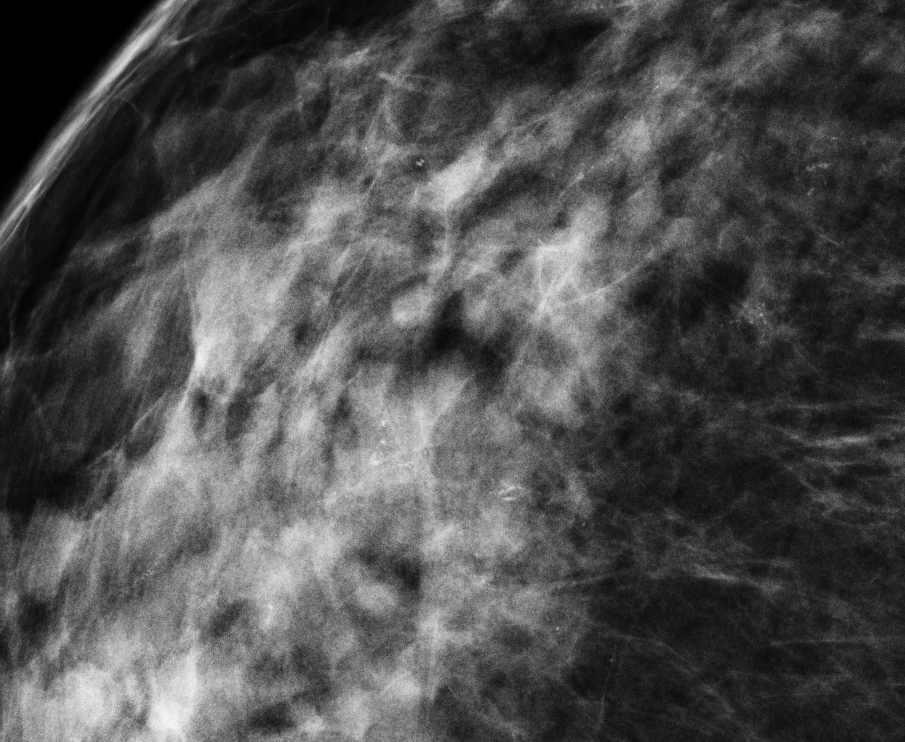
Cropped detail of a digital mammogram.
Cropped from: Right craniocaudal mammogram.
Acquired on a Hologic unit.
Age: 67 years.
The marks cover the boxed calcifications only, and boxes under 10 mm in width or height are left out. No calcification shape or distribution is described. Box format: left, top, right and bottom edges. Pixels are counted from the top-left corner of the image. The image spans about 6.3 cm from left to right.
In the image, one box marks calcifications, at {"left": 711, "top": 115, "right": 855, "bottom": 360}.
Size of the box: about 10 x 17 mm (width x height).